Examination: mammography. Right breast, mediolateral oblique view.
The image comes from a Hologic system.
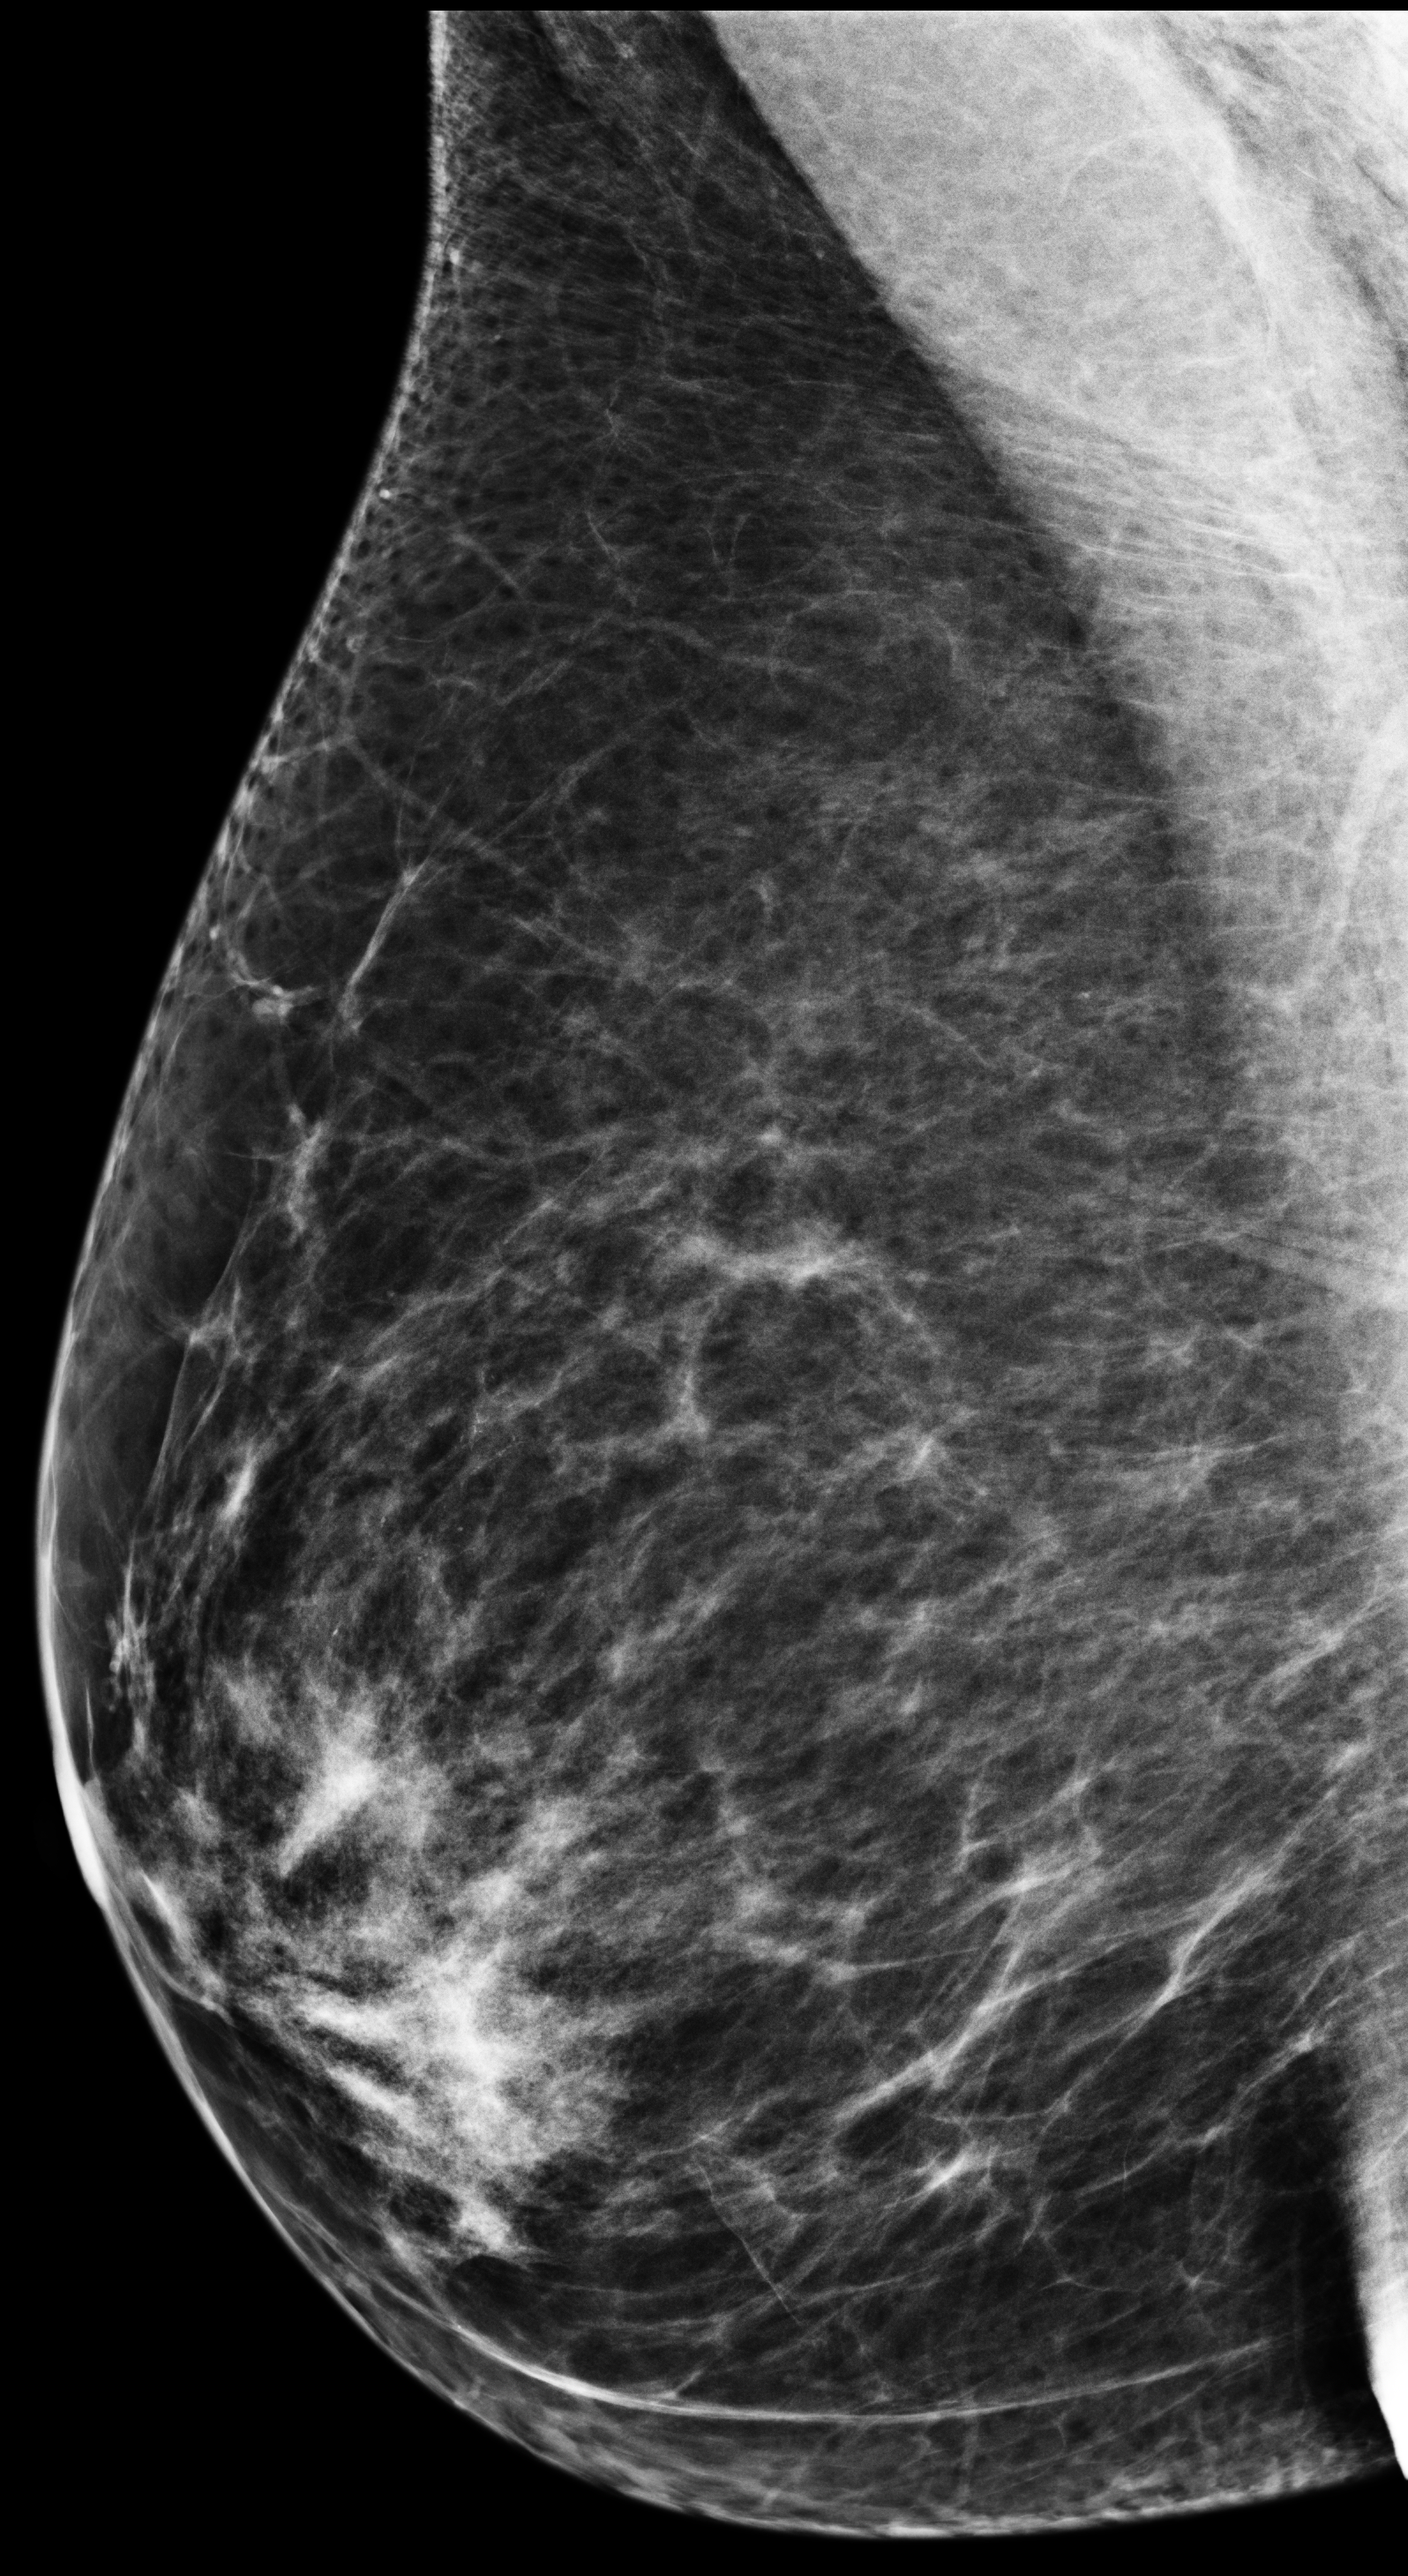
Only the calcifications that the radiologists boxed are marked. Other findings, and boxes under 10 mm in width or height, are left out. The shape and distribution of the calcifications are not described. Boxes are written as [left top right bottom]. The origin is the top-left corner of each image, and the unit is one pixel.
The radiologists marked microcalcifications in image 1: [320 1377 543 1685].
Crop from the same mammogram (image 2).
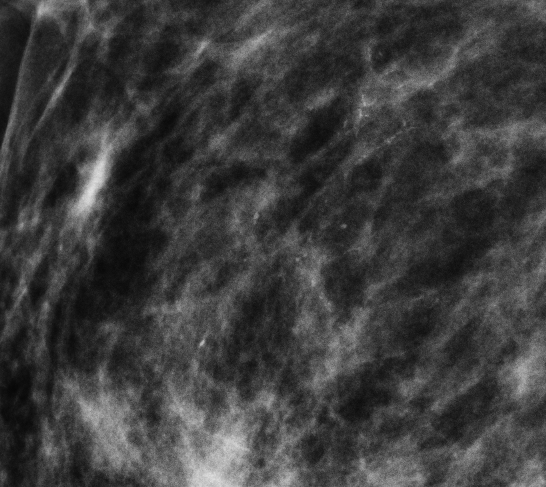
The radiologists marked microcalcifications in image 2: [185 54 438 403].